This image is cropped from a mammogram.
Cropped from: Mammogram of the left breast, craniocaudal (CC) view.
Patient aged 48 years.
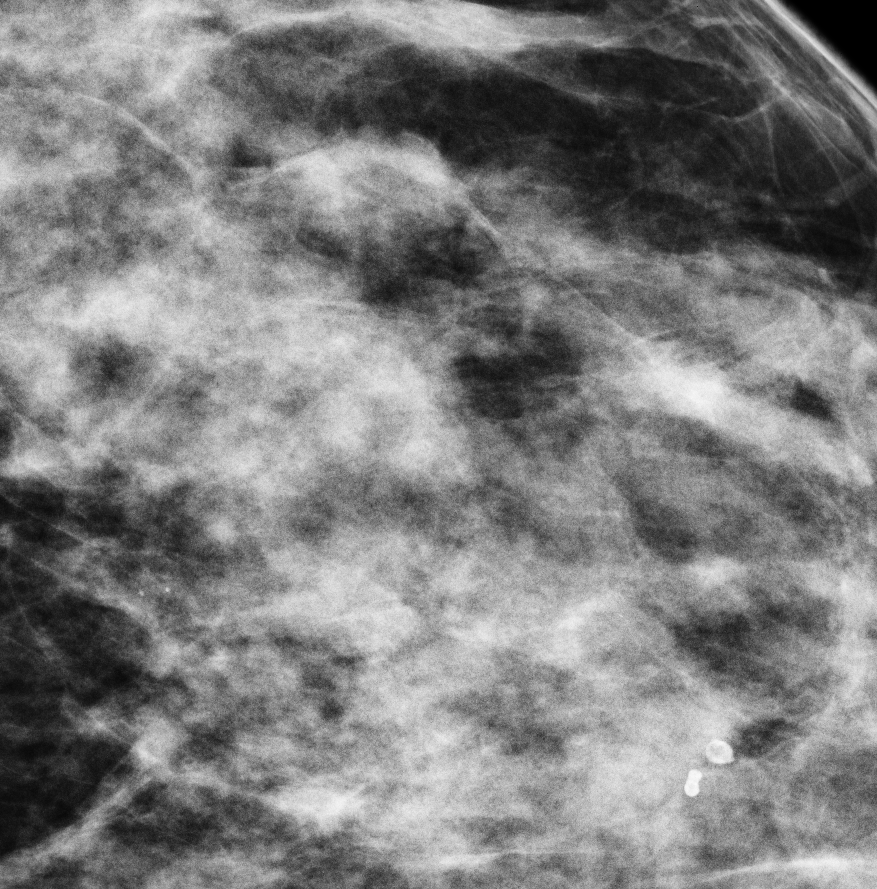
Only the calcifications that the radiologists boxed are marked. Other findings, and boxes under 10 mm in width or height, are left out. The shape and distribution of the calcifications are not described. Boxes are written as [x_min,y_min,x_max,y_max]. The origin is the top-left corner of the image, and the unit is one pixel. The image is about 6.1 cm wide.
In the image, one box marks calcifications, at [60,473,246,647].
The box measures about 13 x 12 mm (width x height).